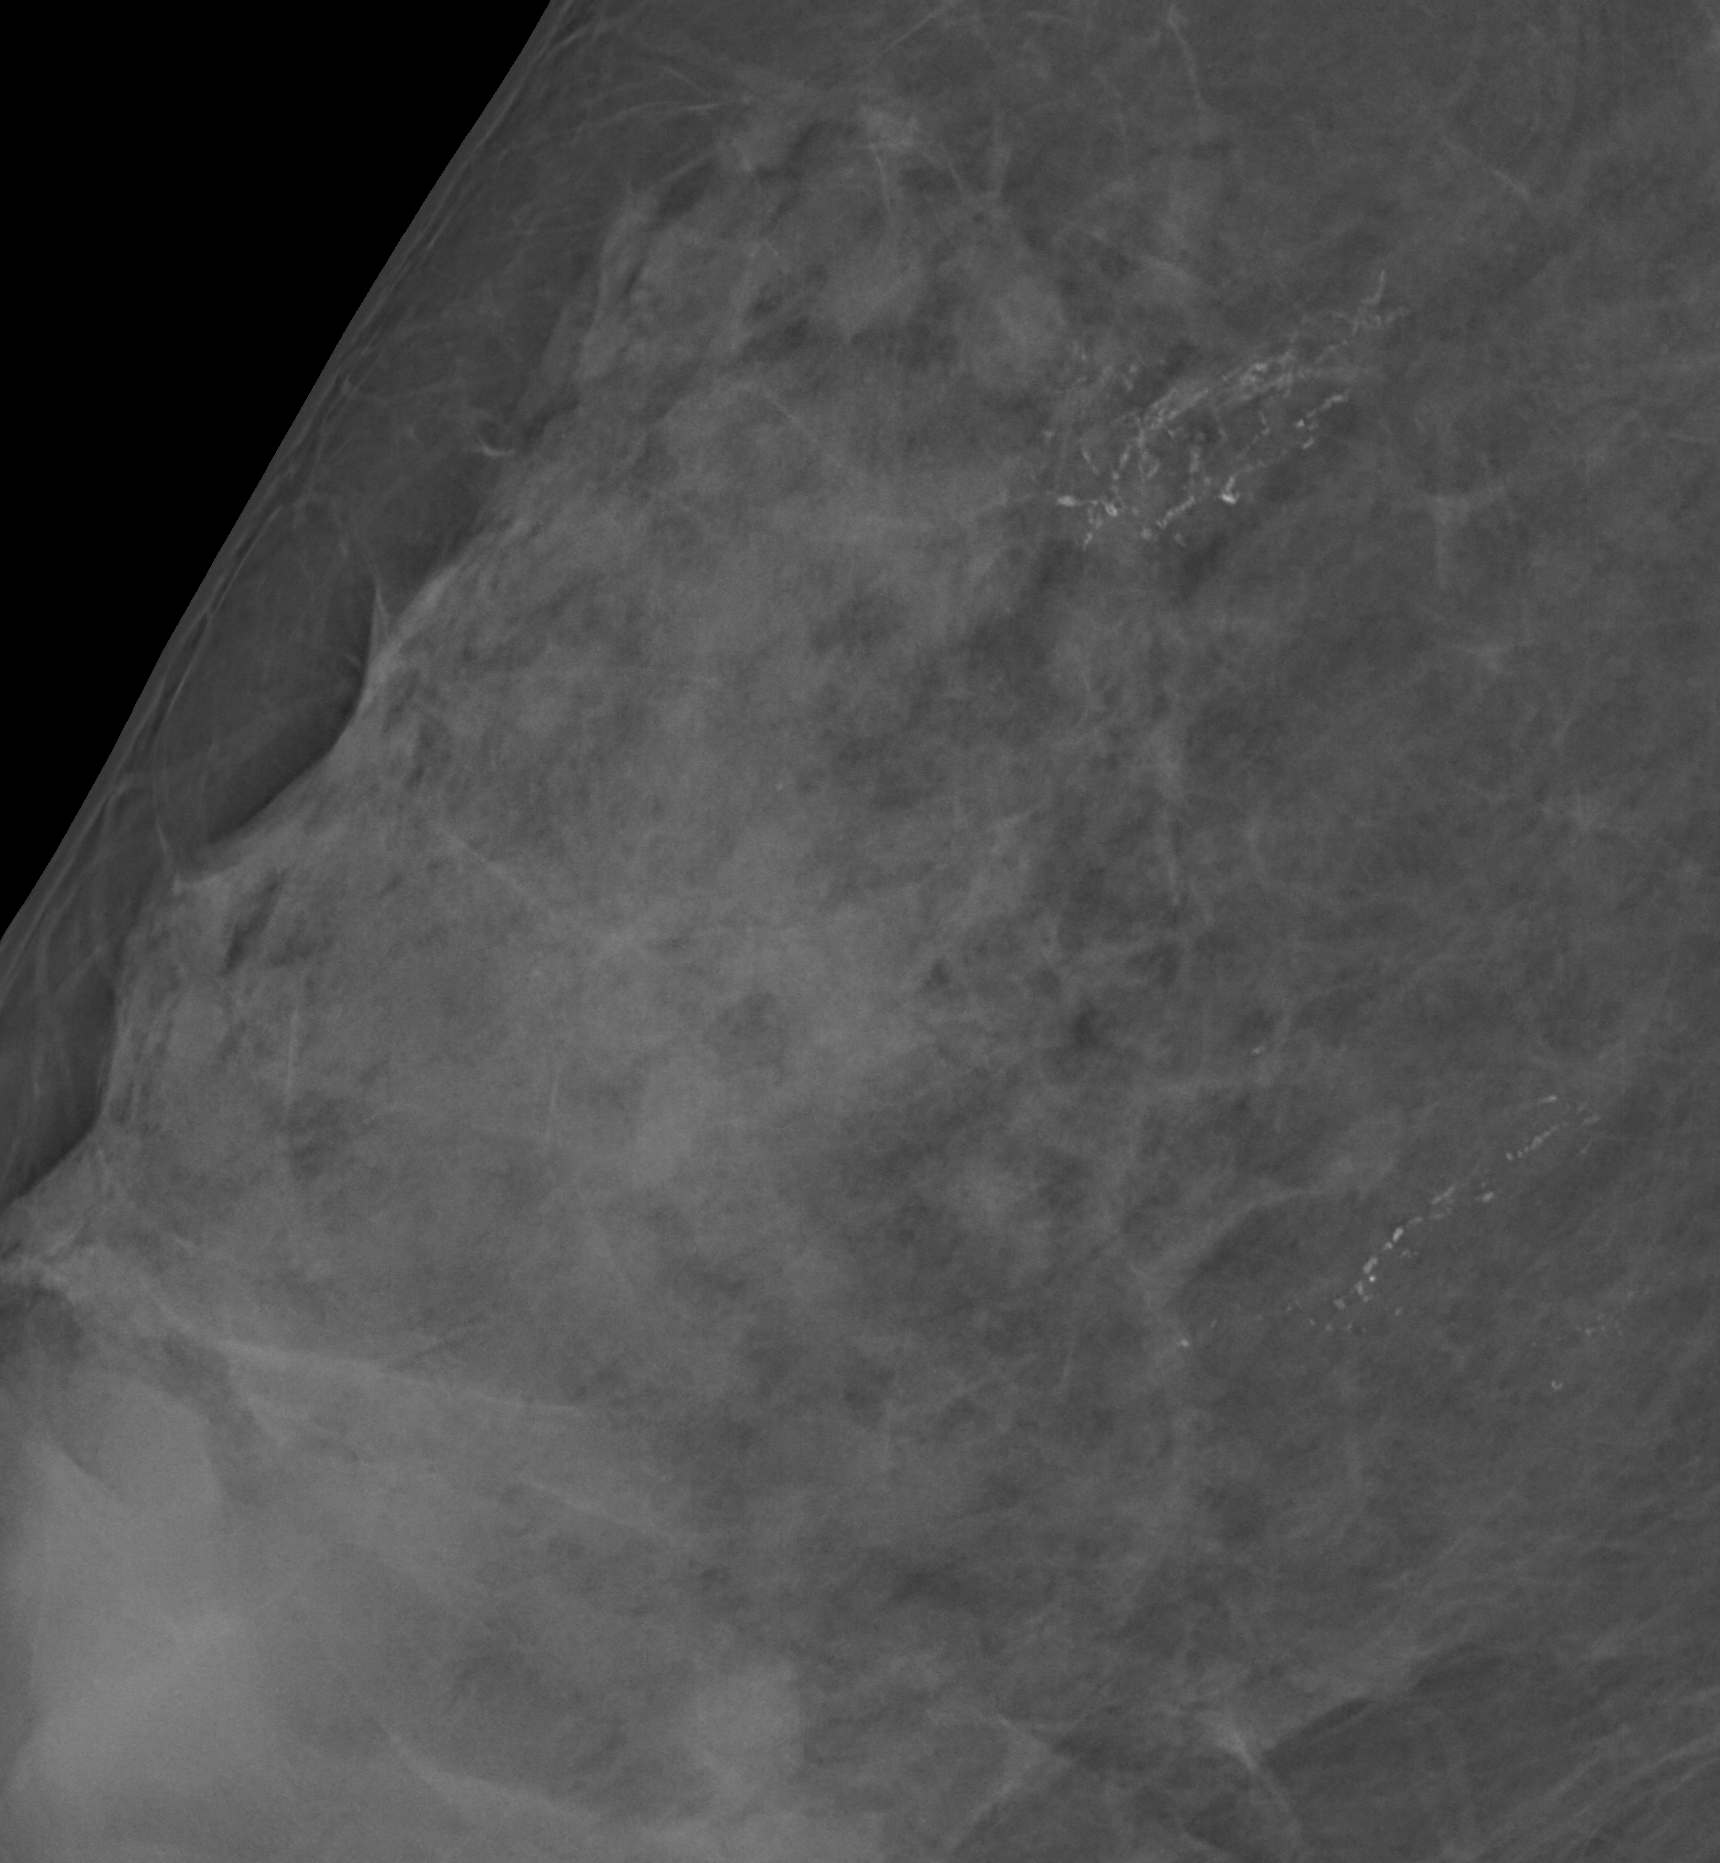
Part of a mammogram, cropped from the full view.
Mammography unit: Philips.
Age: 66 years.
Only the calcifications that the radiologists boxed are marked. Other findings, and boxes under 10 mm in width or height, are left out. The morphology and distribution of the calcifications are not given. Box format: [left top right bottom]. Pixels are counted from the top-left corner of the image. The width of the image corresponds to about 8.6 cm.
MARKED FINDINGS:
Marked: calcifications, at [984 249 1416 587] and [1140 1060 1642 1417].
Size of the boxes: about 22 x 17 mm and 25 x 18 mm (width x height).